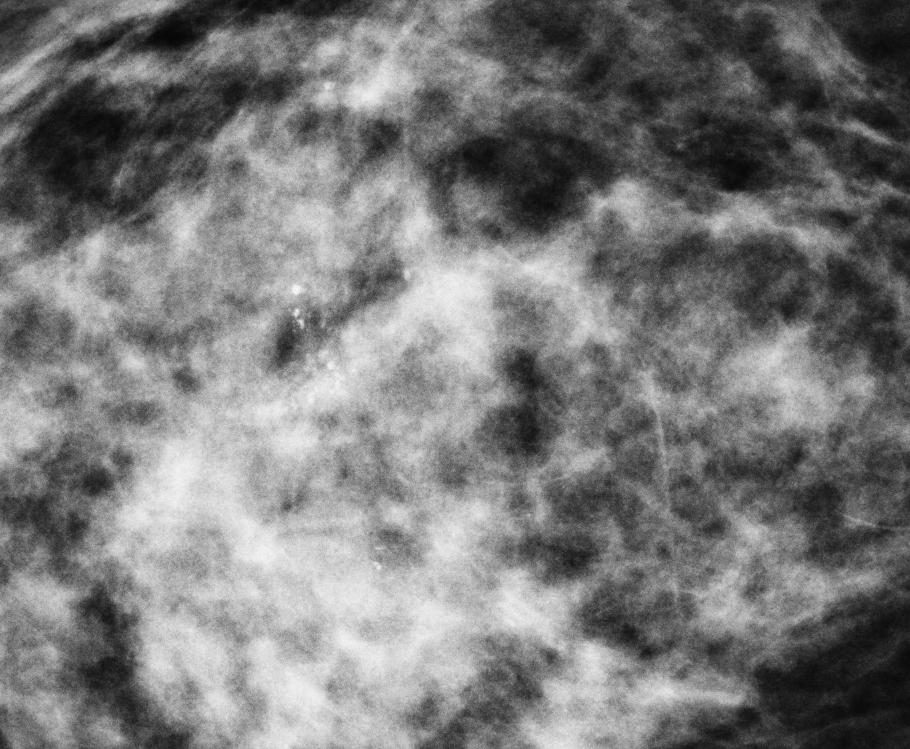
Close-up crop from a mammogram.
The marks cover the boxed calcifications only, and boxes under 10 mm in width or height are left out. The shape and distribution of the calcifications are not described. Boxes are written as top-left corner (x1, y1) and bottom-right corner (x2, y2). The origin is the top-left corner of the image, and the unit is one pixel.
Marked: microcalcifications, at {"x1": 246, "y1": 270, "x2": 393, "y2": 421}.